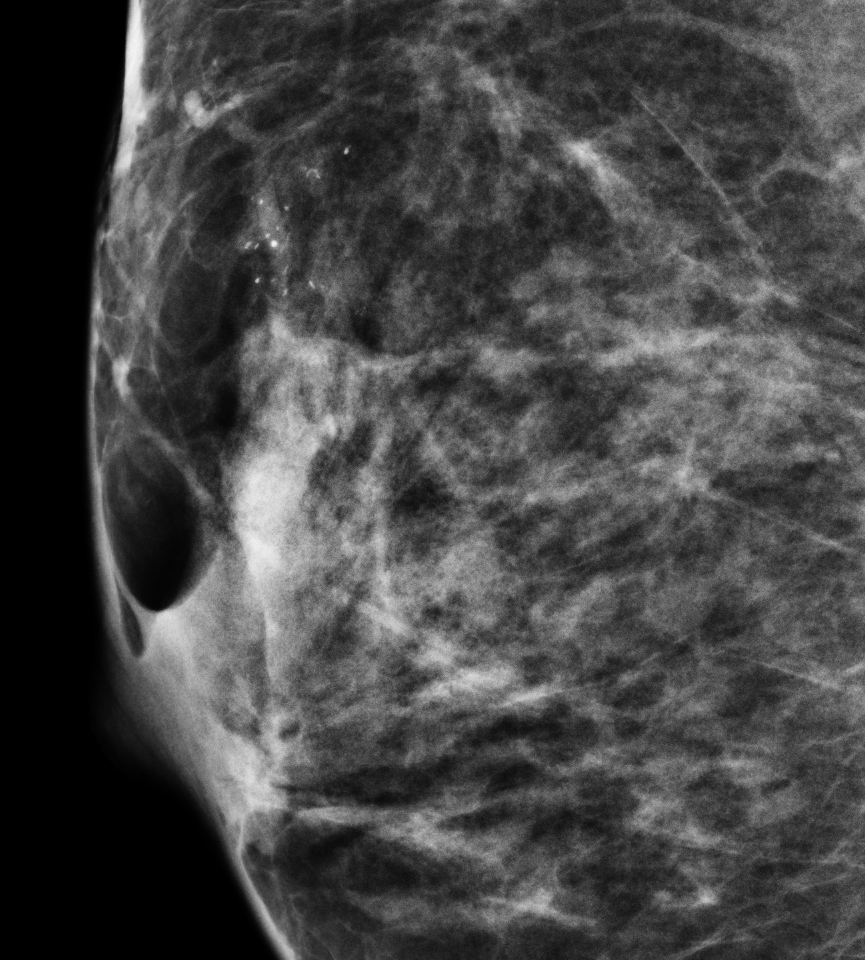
Cropped detail of a digital mammogram.
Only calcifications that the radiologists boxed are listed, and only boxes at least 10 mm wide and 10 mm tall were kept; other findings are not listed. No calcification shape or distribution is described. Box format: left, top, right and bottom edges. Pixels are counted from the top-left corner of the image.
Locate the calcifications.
Calcifications are marked (one box): {"left": 245, "top": 102, "right": 400, "bottom": 350}.